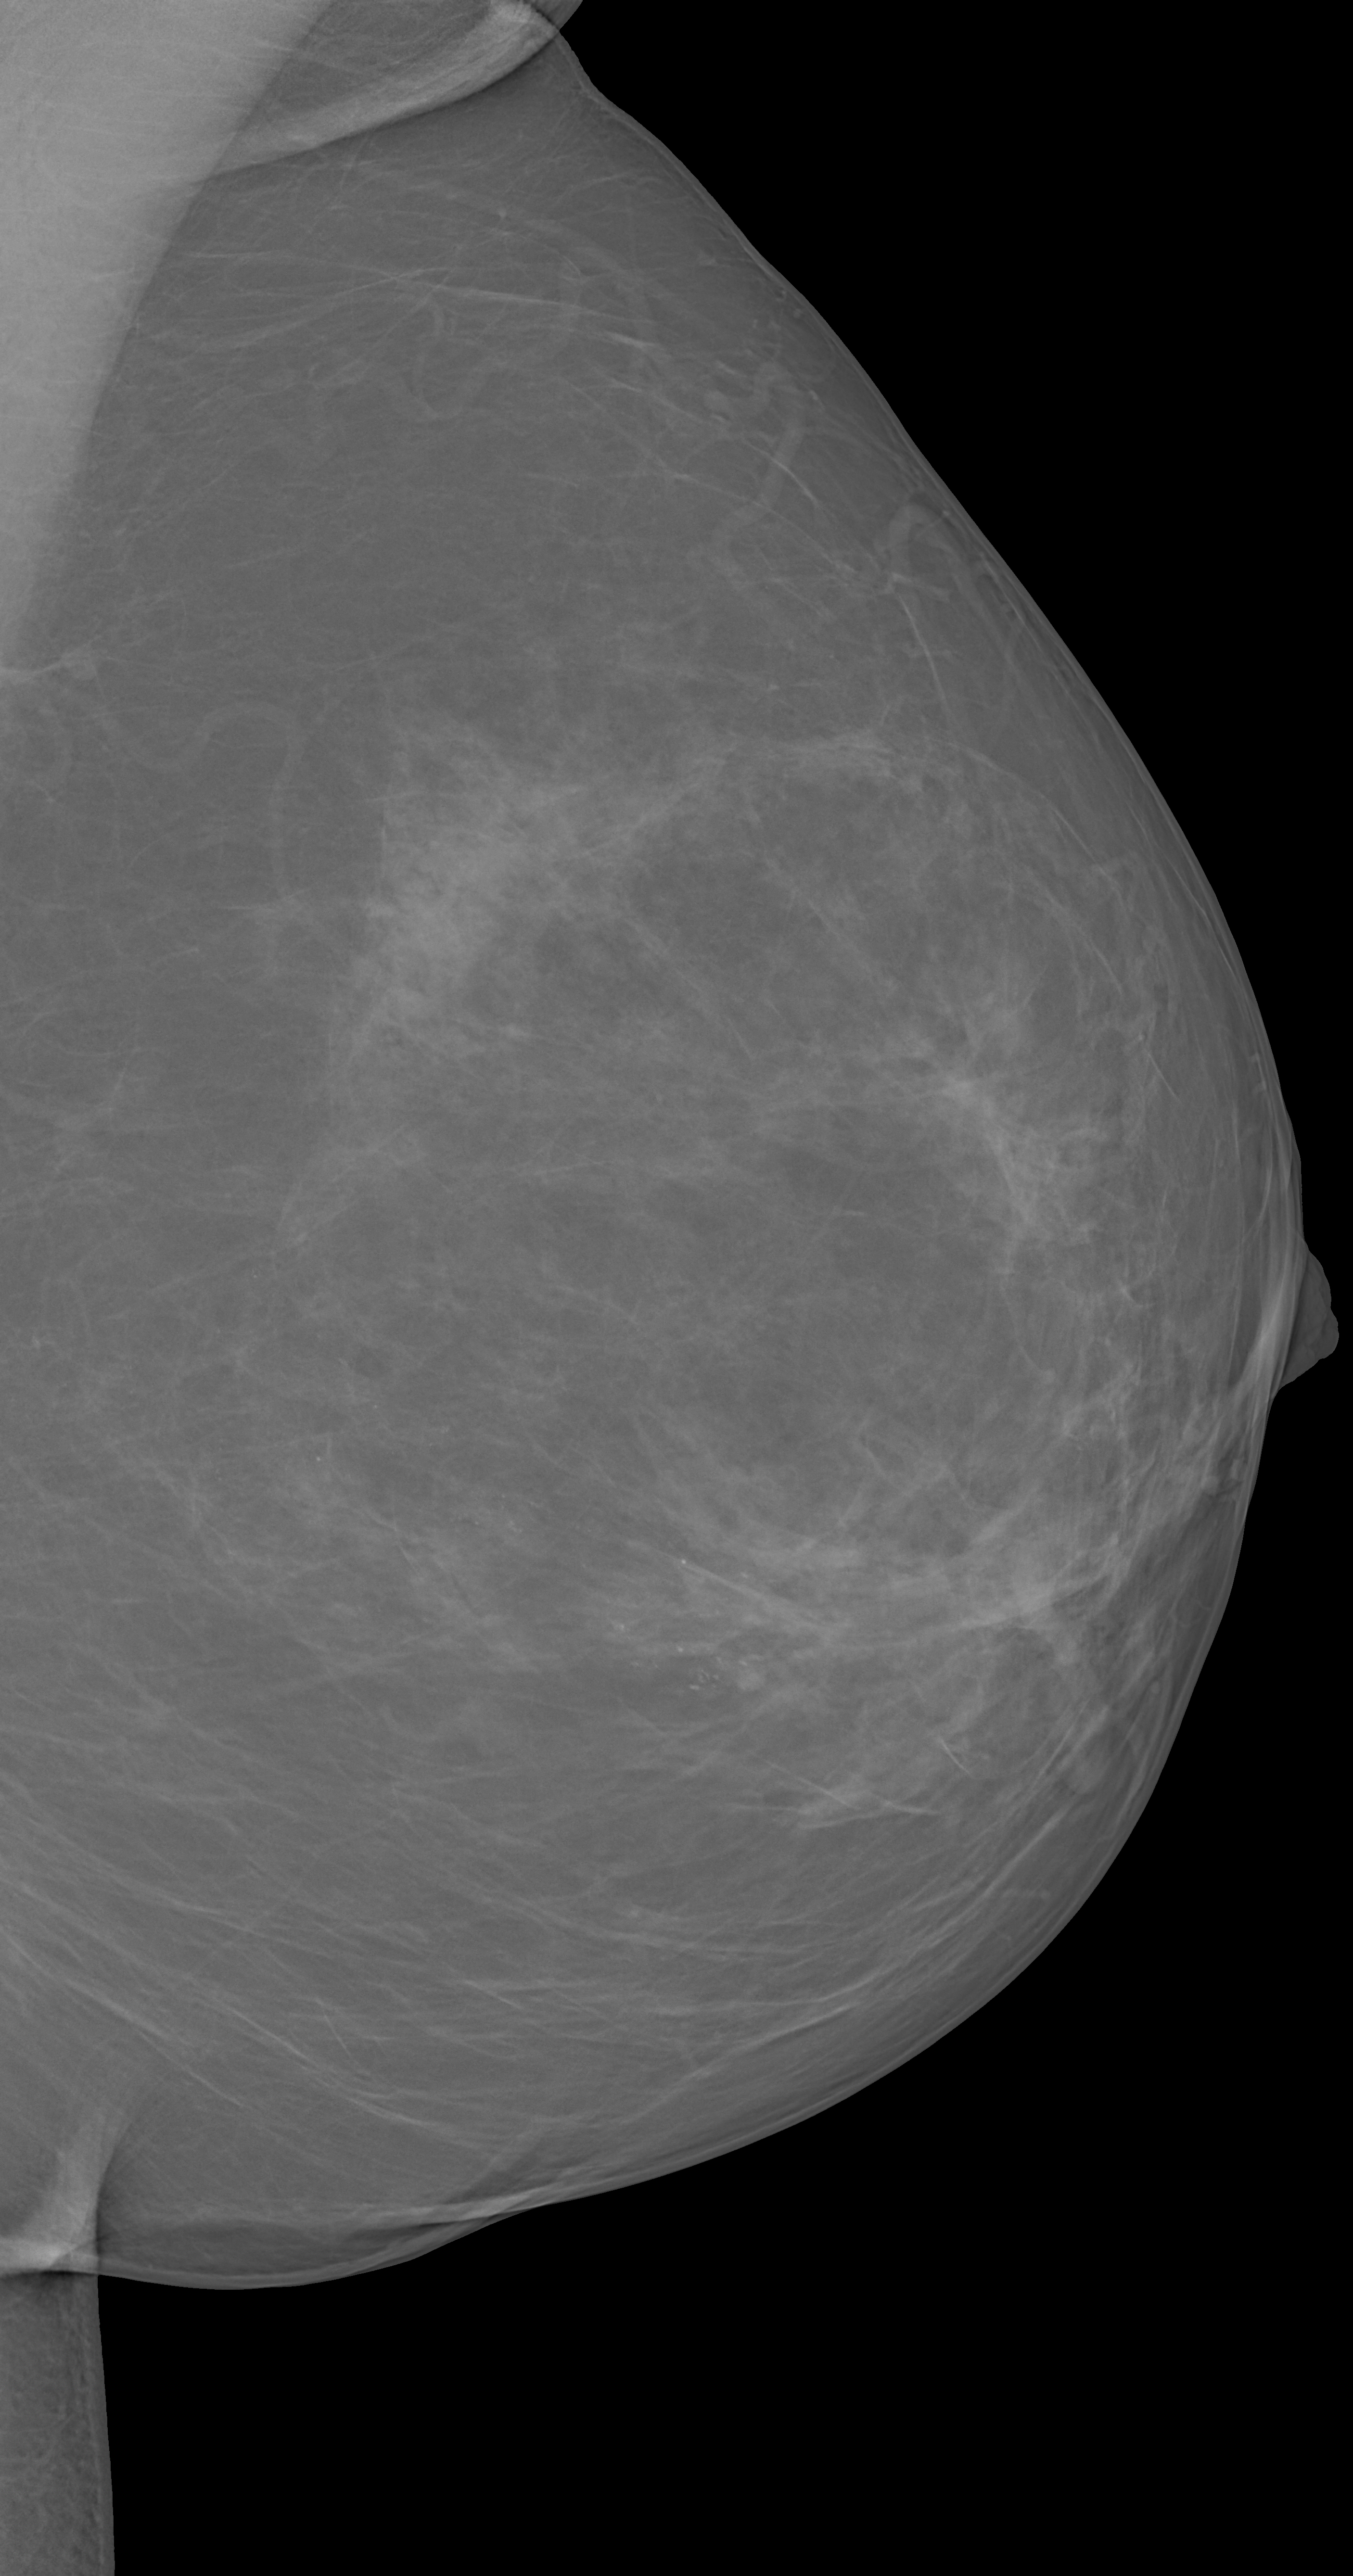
Digital mammography, left breast, mediolateral oblique (MLO) projection.
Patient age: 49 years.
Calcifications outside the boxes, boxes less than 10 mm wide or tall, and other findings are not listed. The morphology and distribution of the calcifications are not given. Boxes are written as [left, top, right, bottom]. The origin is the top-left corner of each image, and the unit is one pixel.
Microcalcifications are marked in image 1 (one box): [243, 1298, 939, 1723].
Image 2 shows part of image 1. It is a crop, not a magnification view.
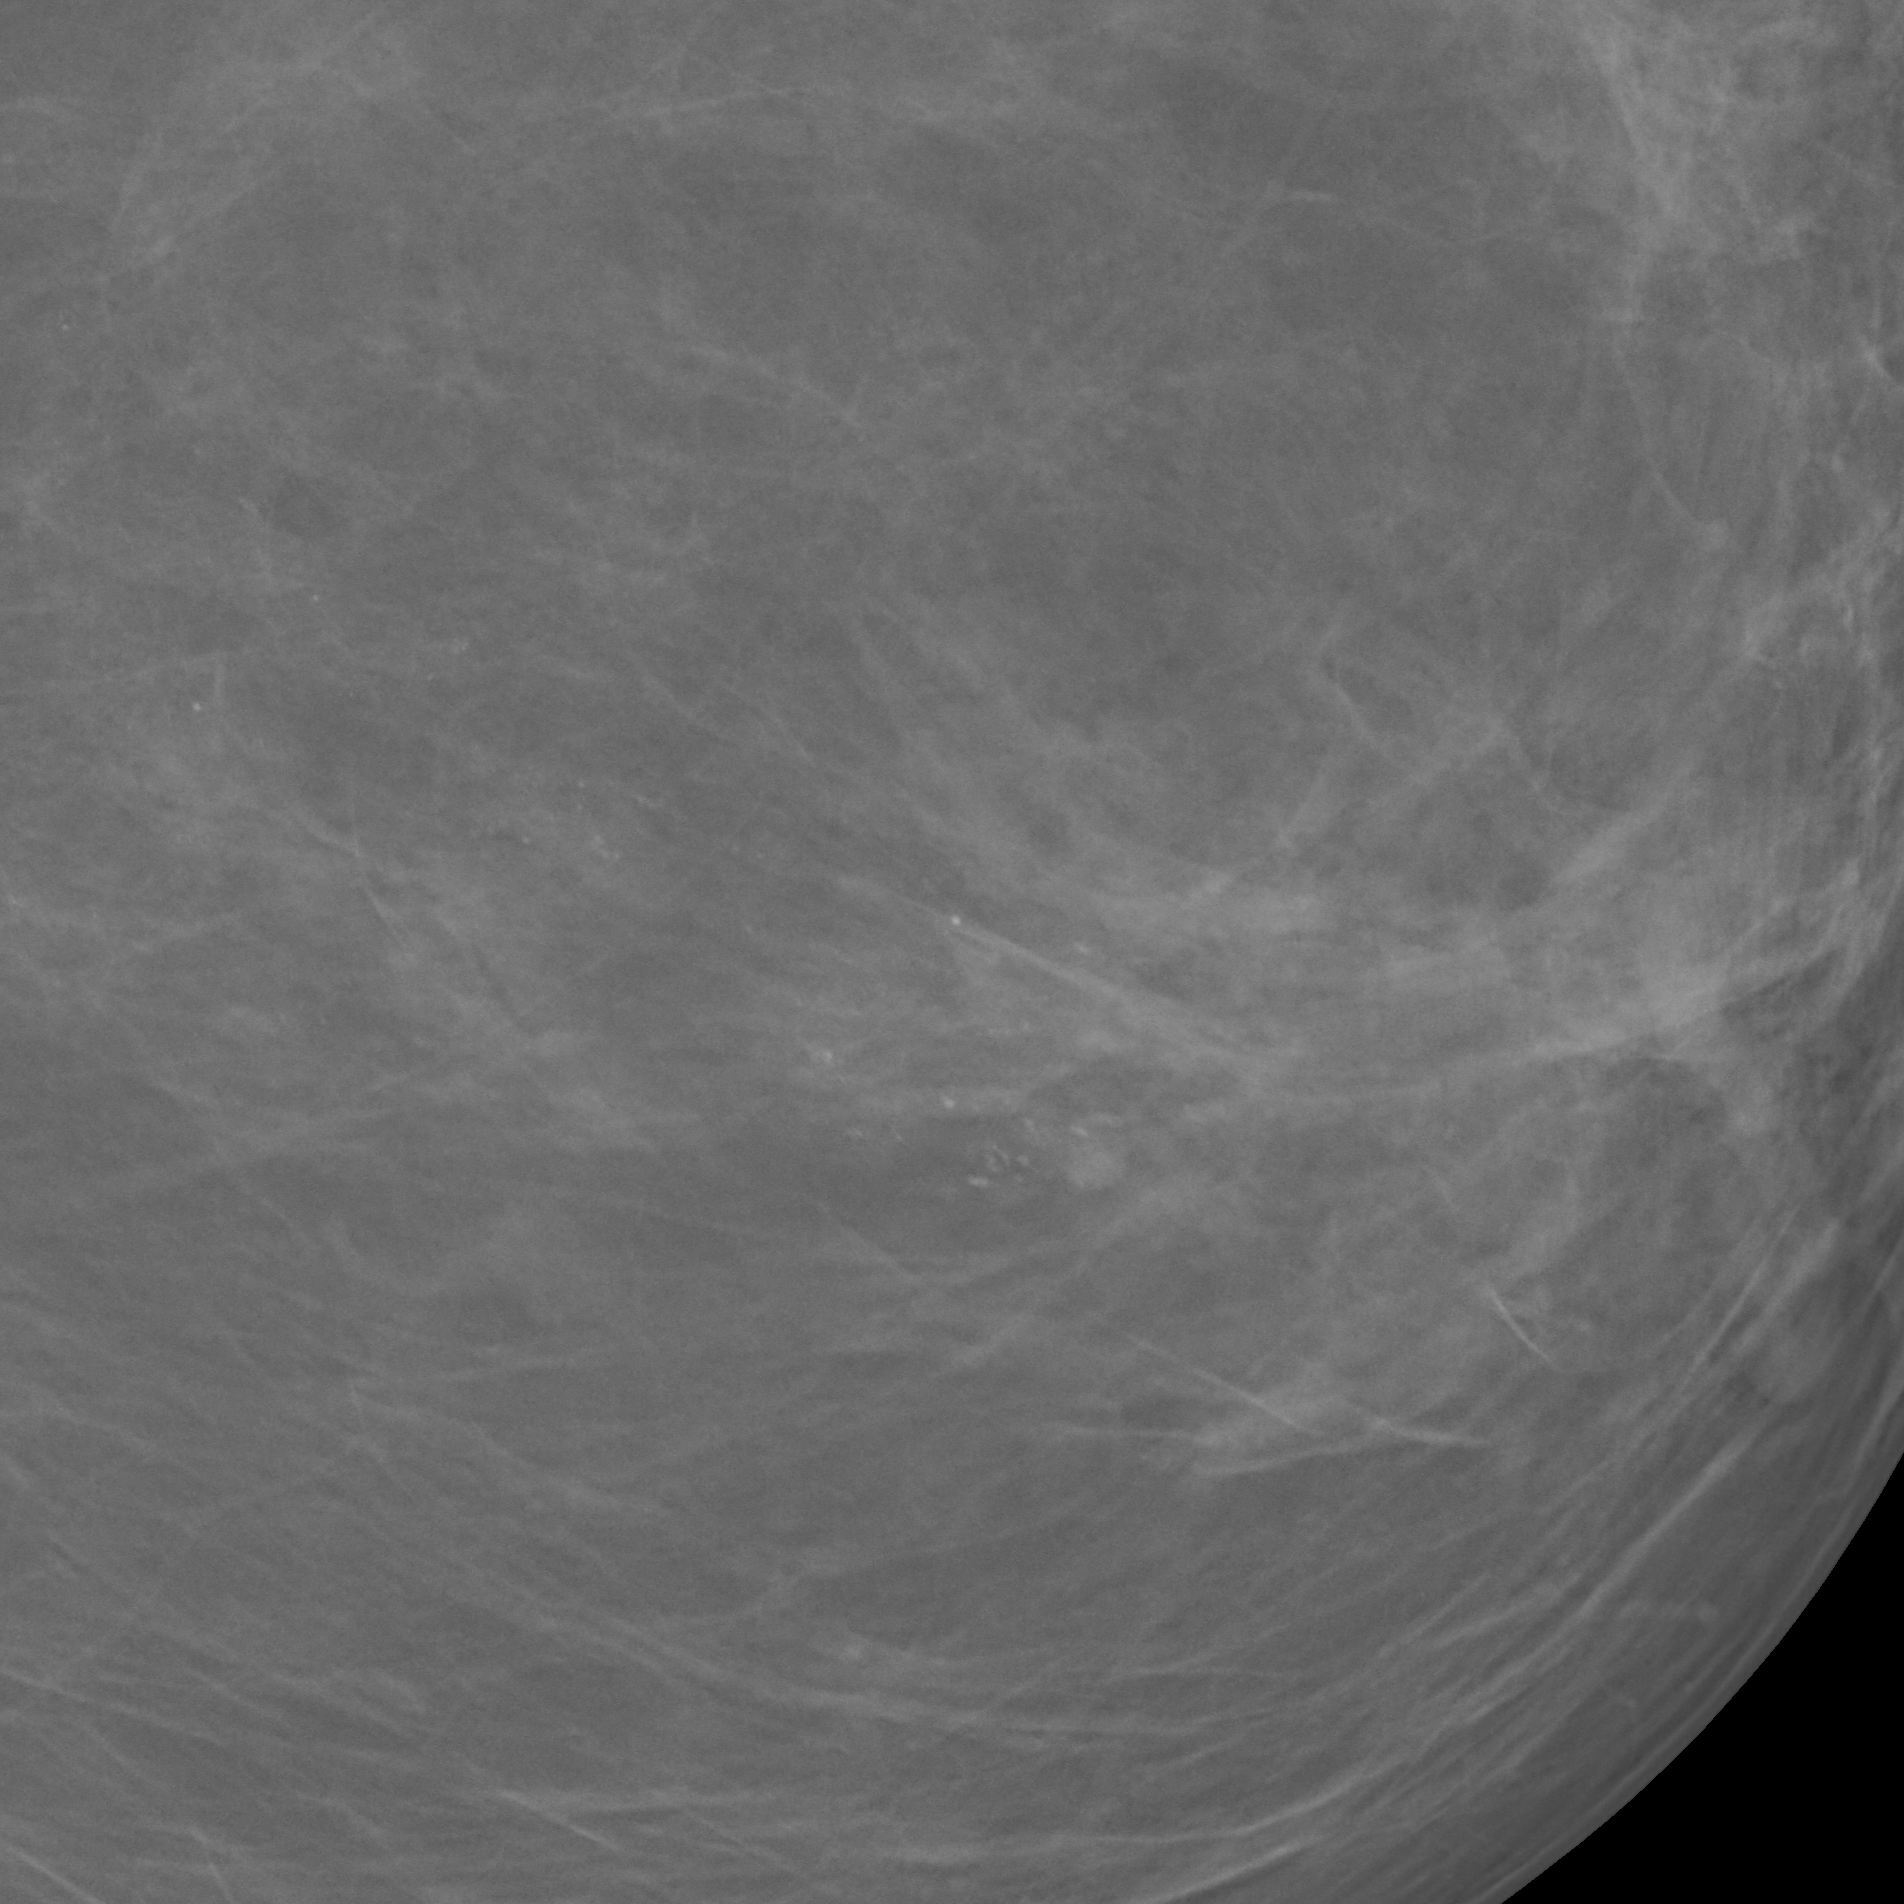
Microcalcifications are marked in image 2 (one box): [41, 372, 1486, 1255].